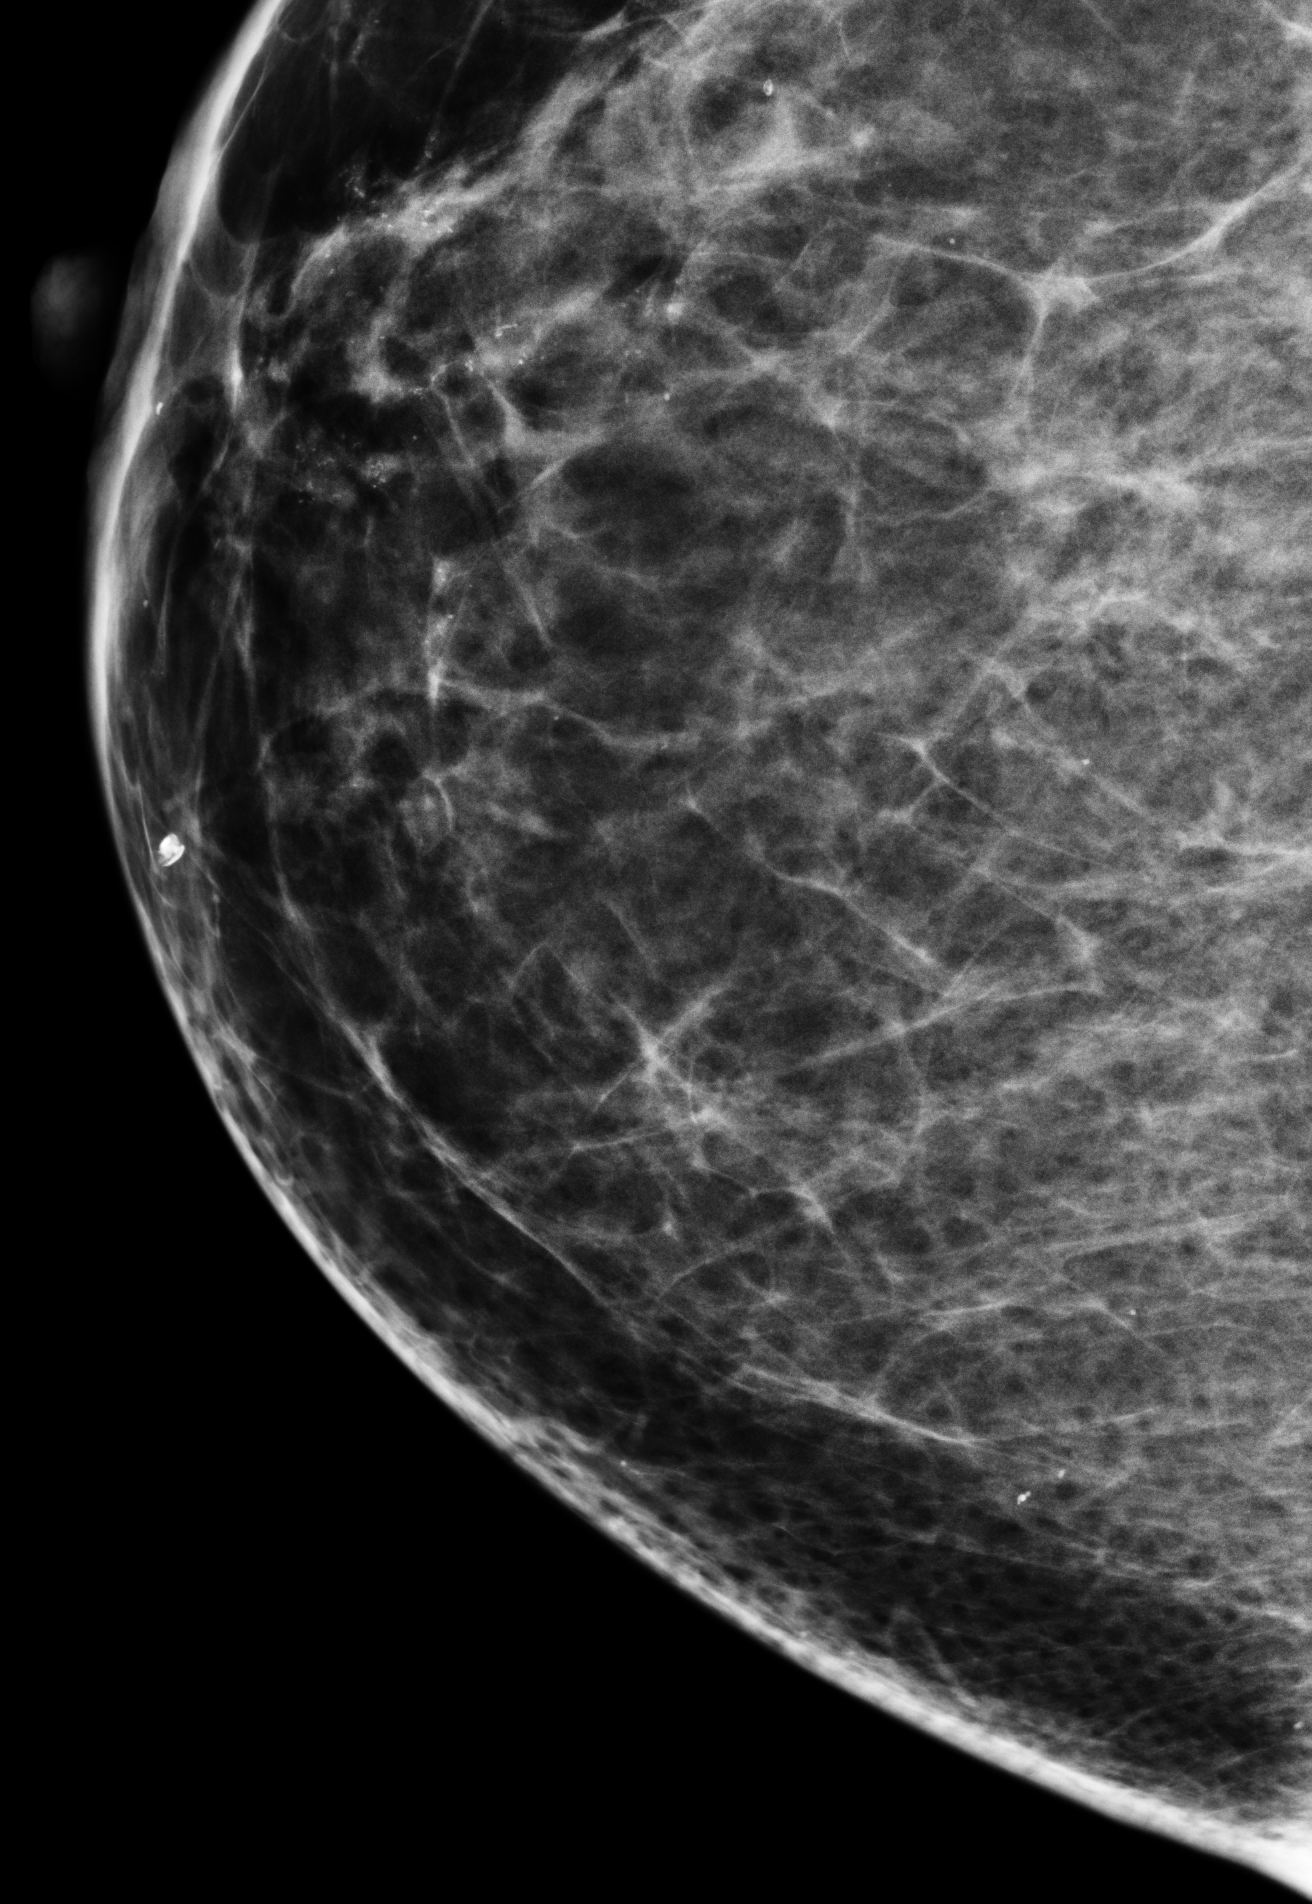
This image is cropped from a mammogram.
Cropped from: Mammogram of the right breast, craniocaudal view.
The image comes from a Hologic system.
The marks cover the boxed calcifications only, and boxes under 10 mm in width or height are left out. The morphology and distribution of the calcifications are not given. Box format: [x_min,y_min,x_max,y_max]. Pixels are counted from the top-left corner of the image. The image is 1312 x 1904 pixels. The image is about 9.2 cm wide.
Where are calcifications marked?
In the image, one box marks microcalcifications, at [192,137,770,740].
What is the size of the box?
Size of the box: about 40 x 42 mm (width x height).